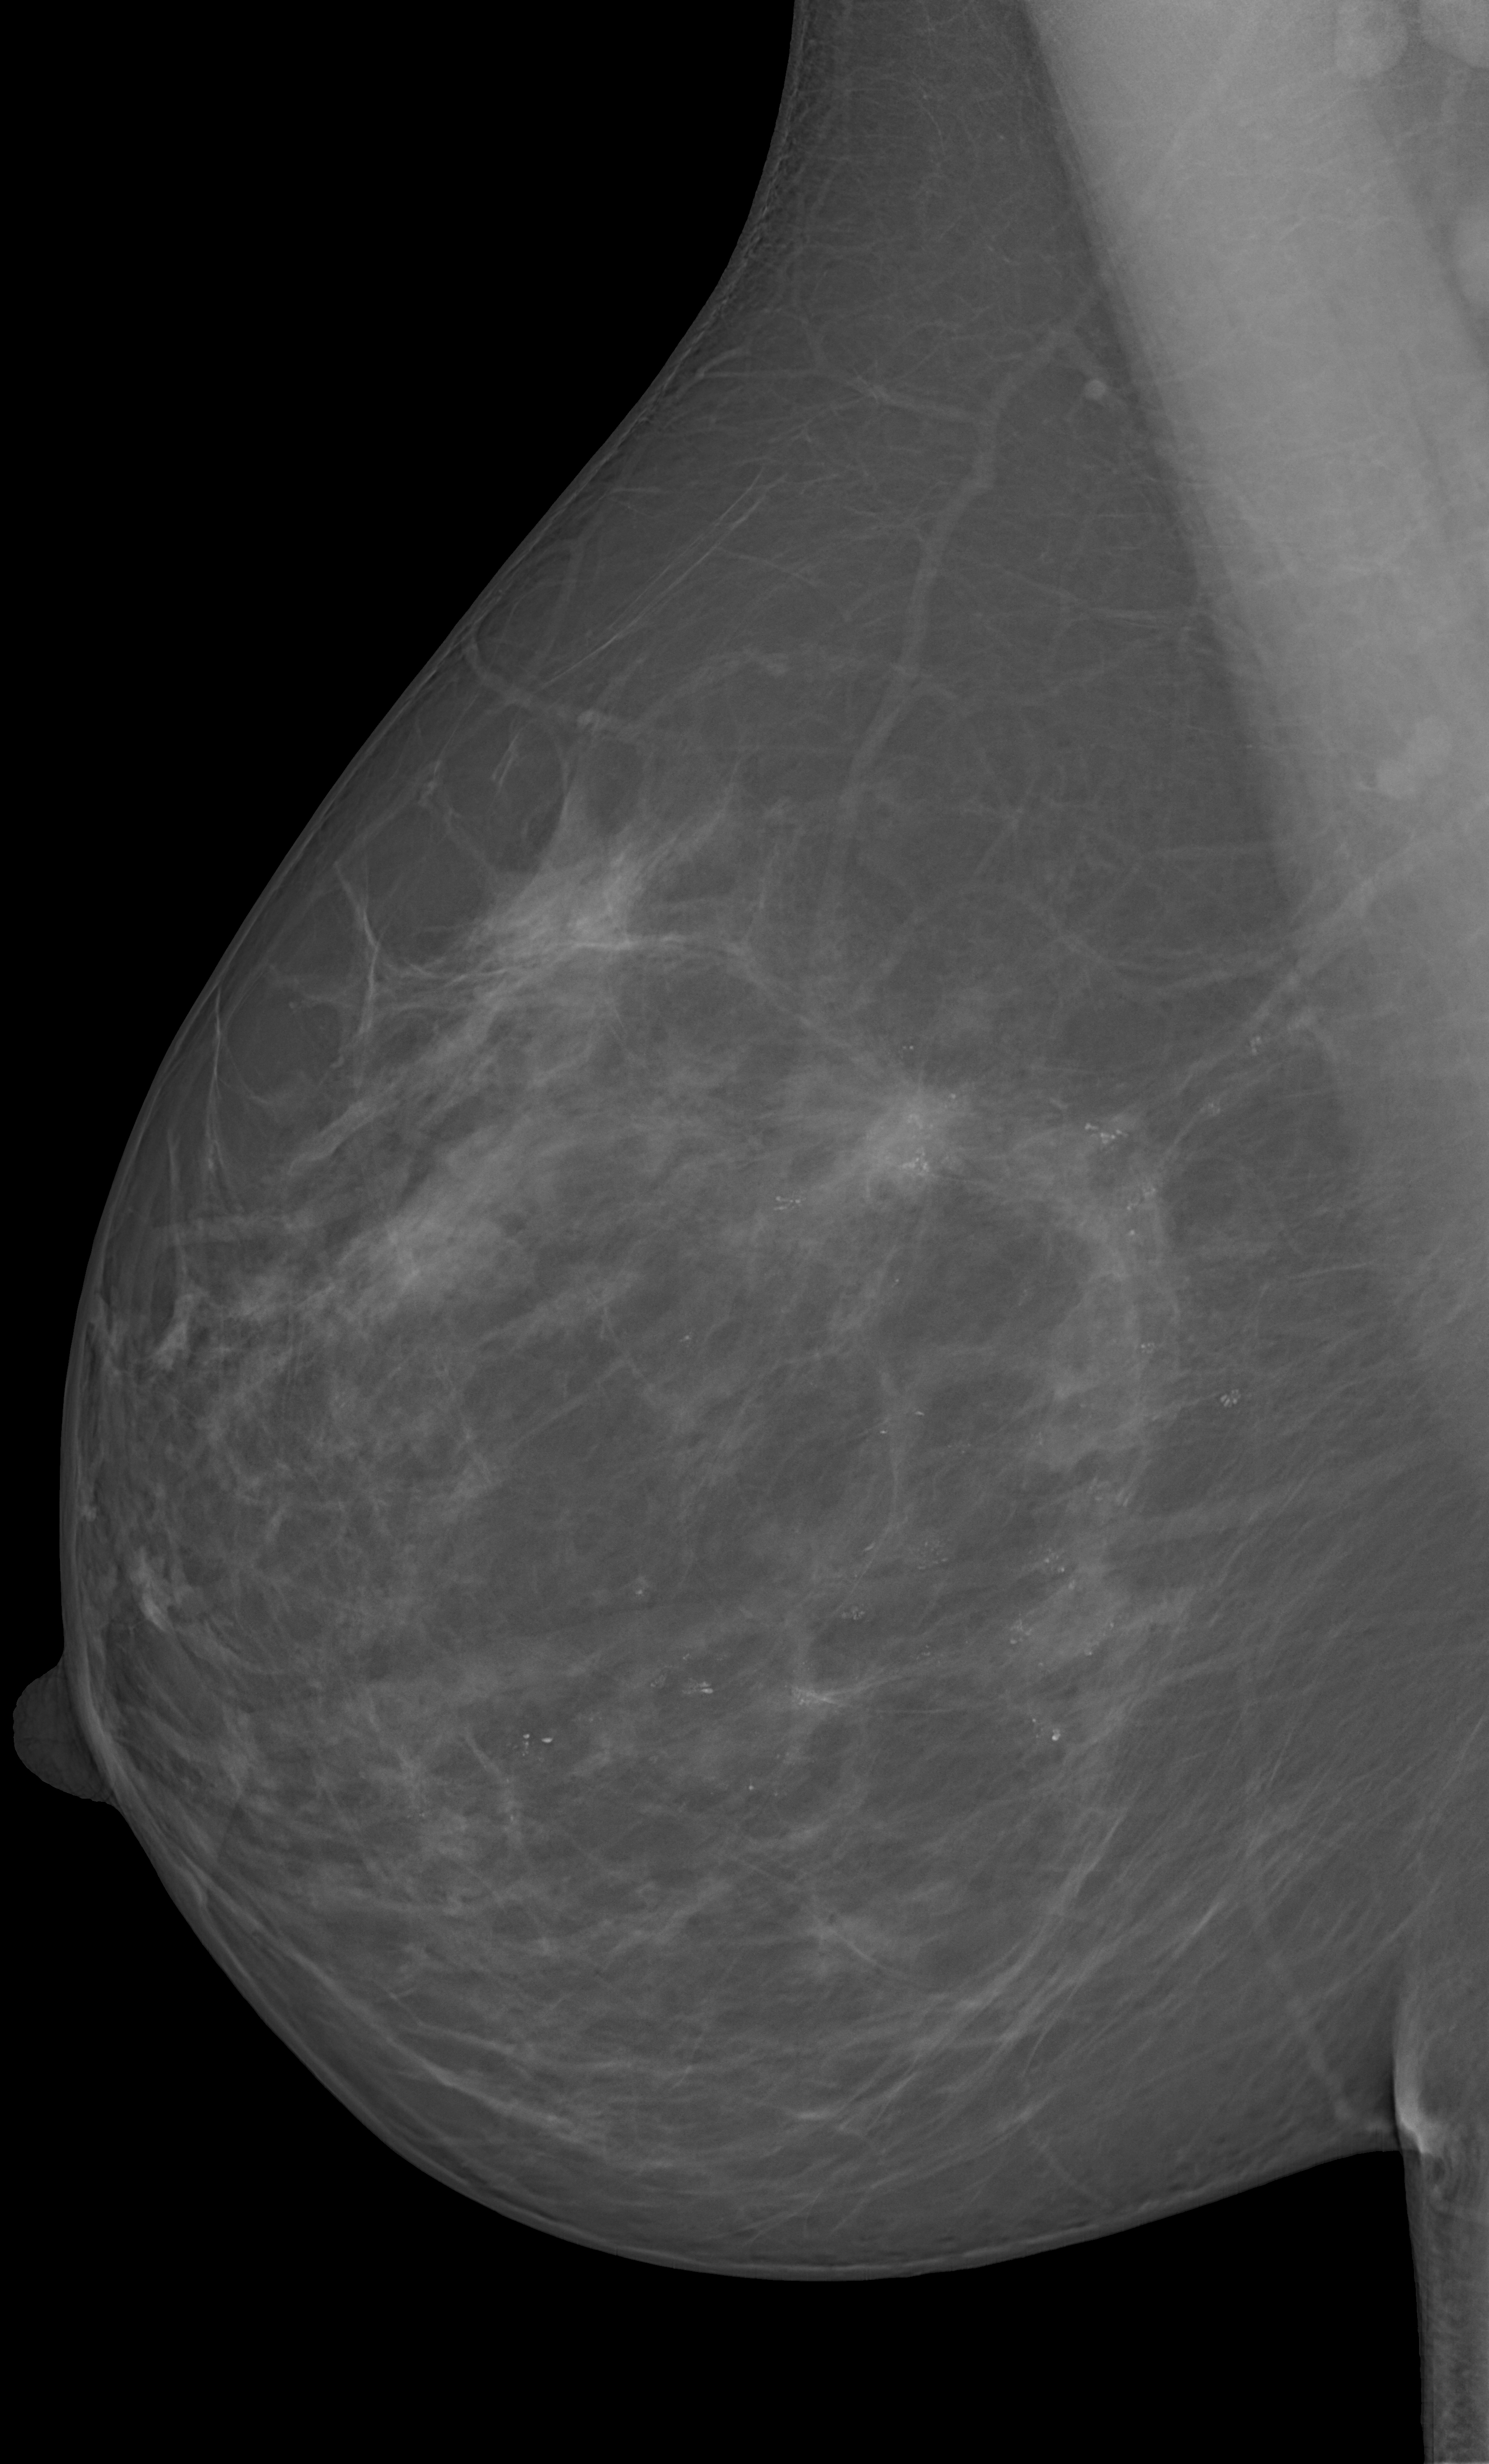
Right MLO mammogram.
The image comes from a Philips system.
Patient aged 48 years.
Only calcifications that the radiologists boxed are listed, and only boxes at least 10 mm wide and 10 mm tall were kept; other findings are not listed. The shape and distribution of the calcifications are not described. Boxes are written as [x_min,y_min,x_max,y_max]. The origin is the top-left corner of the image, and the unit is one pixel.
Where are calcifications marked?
Marked: calcifications, at [462,1079,1201,1843].